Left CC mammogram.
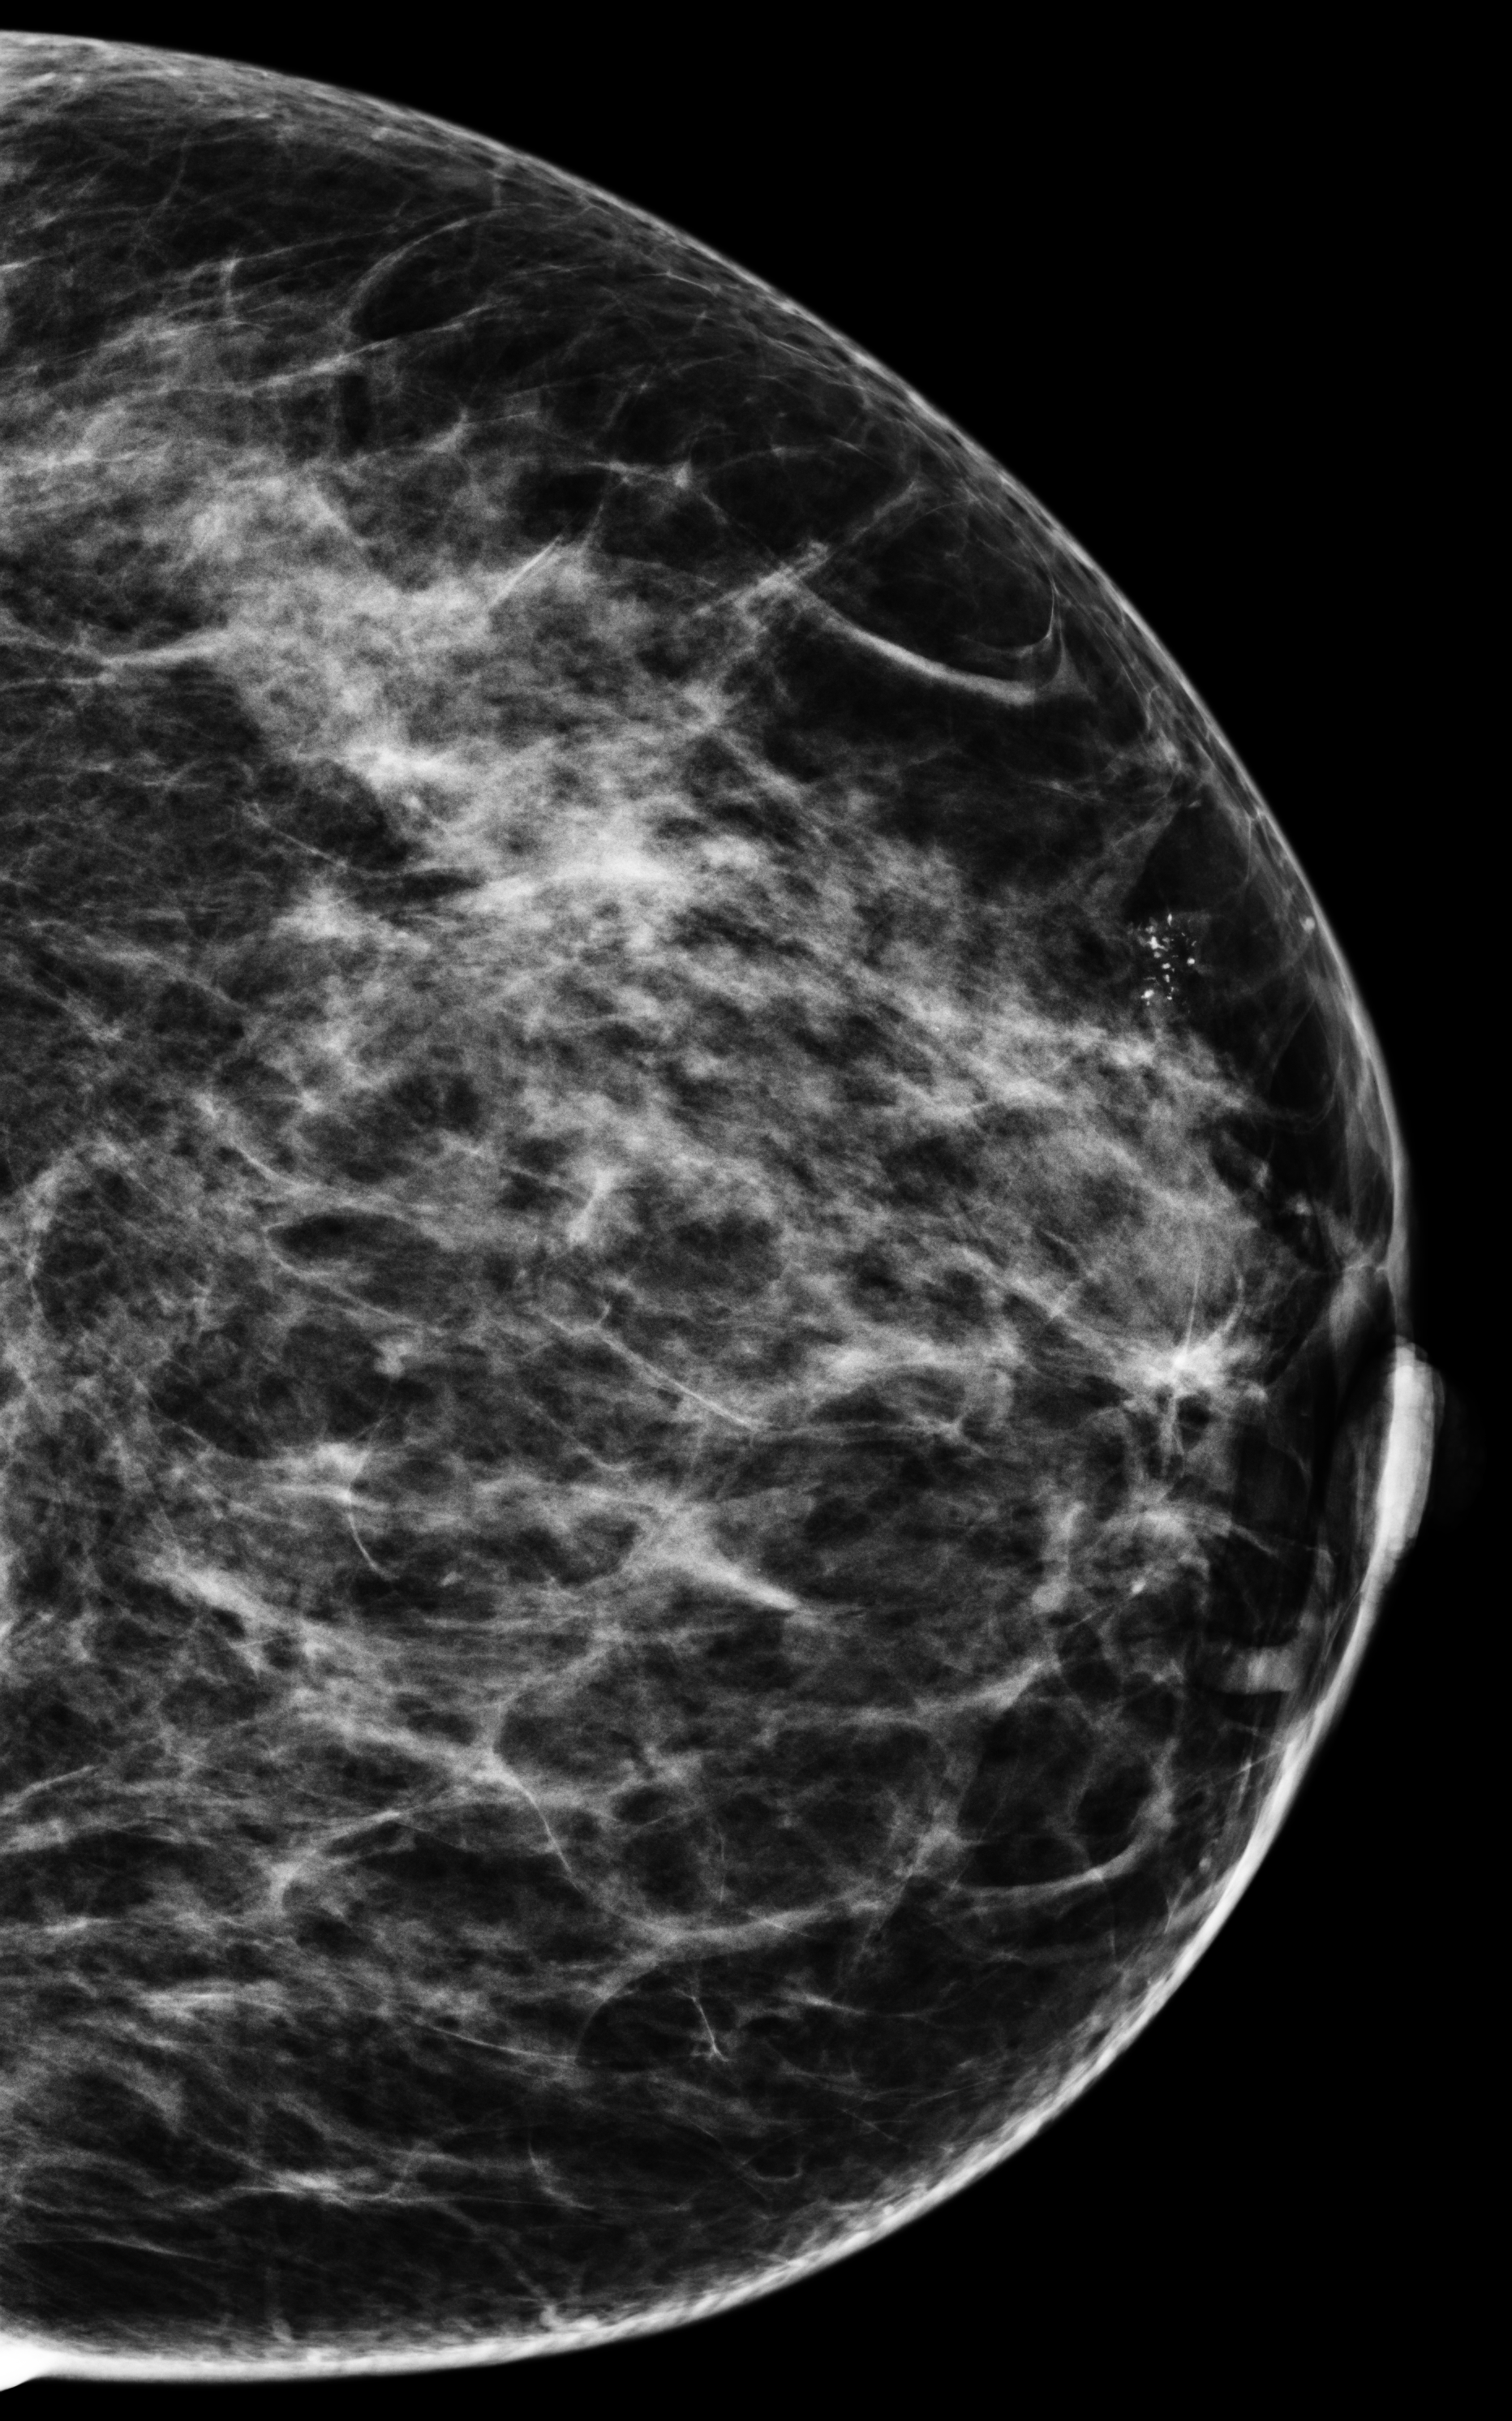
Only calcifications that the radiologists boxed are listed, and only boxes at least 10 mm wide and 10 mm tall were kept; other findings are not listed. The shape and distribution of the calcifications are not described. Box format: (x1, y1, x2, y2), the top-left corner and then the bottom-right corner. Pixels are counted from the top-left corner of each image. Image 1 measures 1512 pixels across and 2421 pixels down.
Marked calcifications in image 1: (1095, 899, 1230, 1034)
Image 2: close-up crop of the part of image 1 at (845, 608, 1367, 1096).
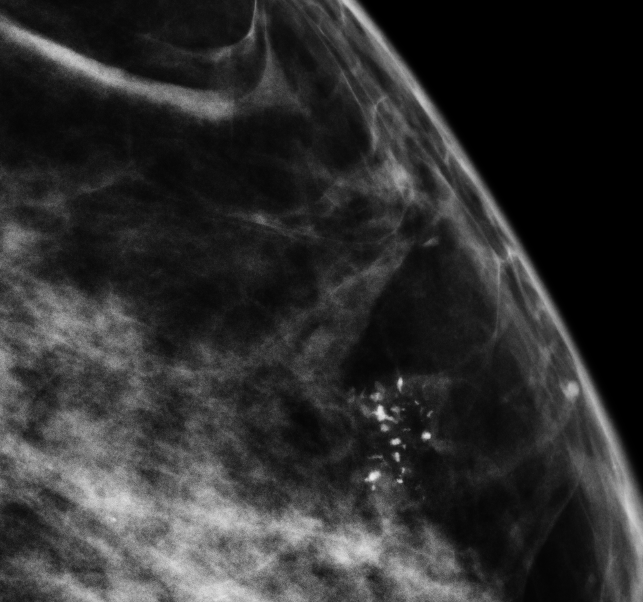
Marked calcifications in image 2: (308, 359, 474, 525)